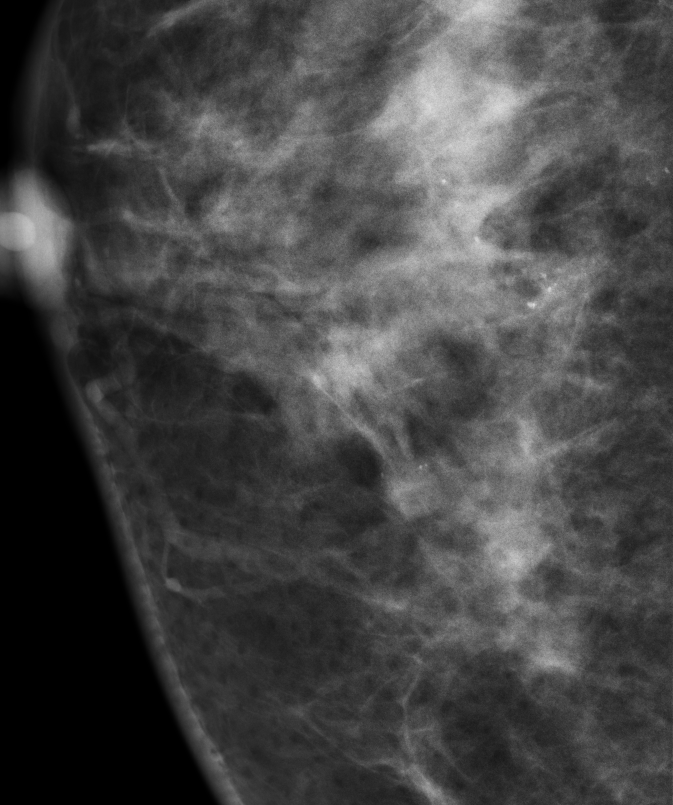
Part of a mammogram, cropped from the full view.
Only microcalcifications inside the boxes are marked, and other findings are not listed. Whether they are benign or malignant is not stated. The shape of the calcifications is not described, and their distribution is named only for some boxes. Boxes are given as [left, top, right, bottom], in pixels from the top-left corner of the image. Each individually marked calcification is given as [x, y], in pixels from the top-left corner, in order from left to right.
{"finding": "microcalcifications", "boxes": [[430, 156, 666, 336]], "calcification_count": 6, "calcifications": [[443, 181], [476, 239], [533, 305], [544, 275], [549, 289], [647, 178]]}